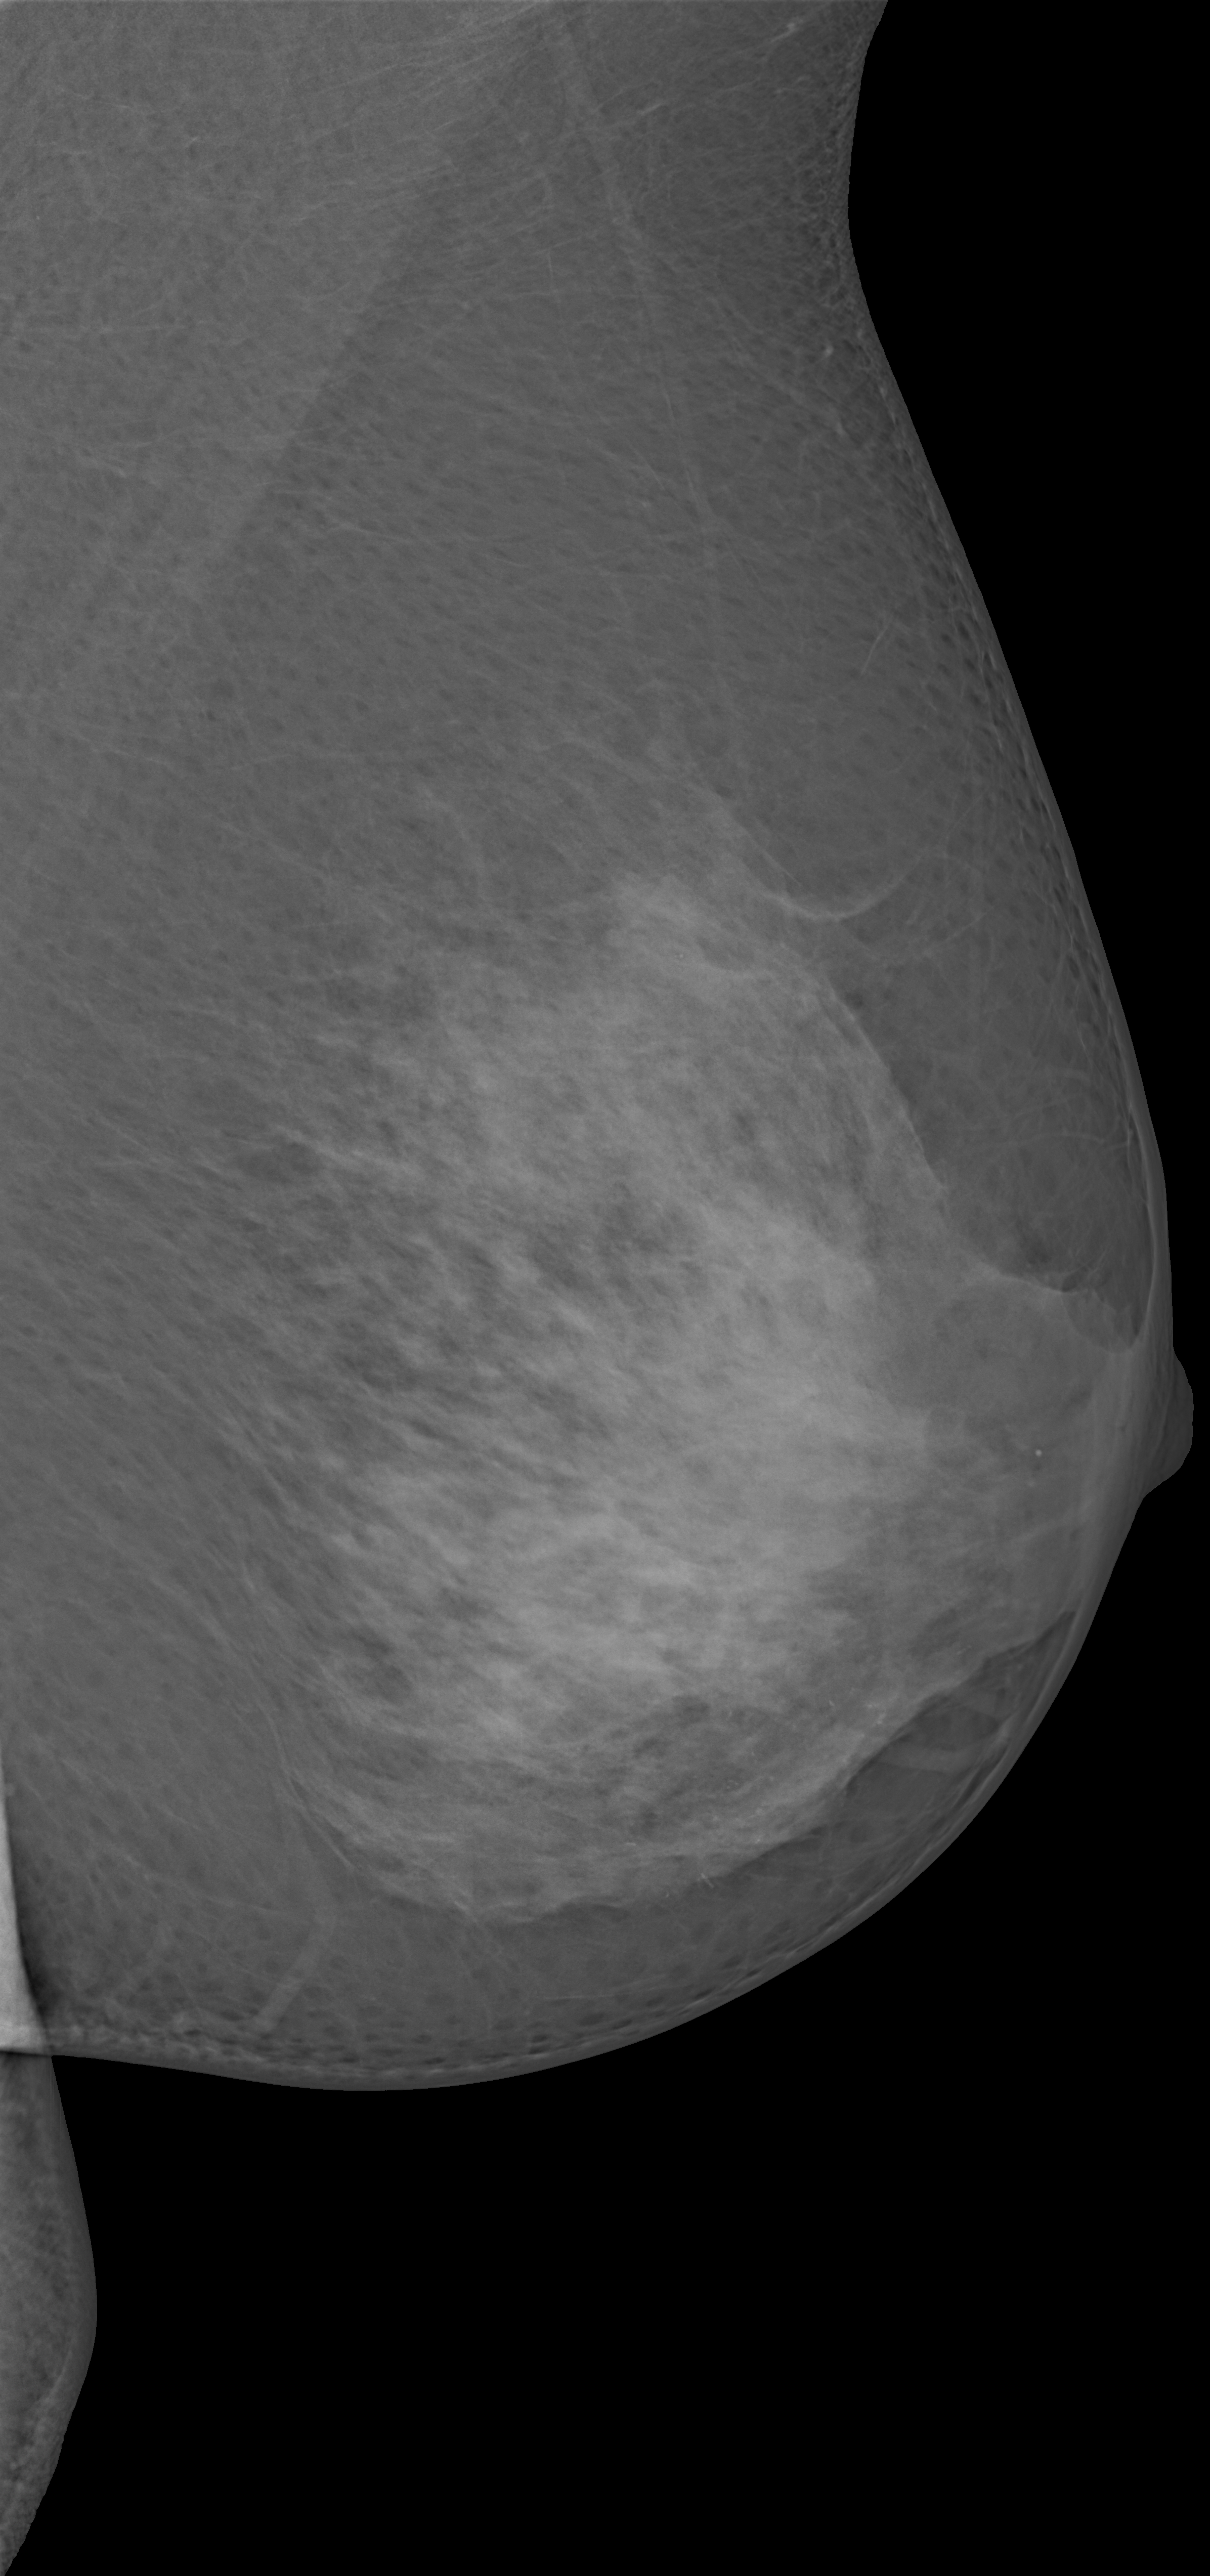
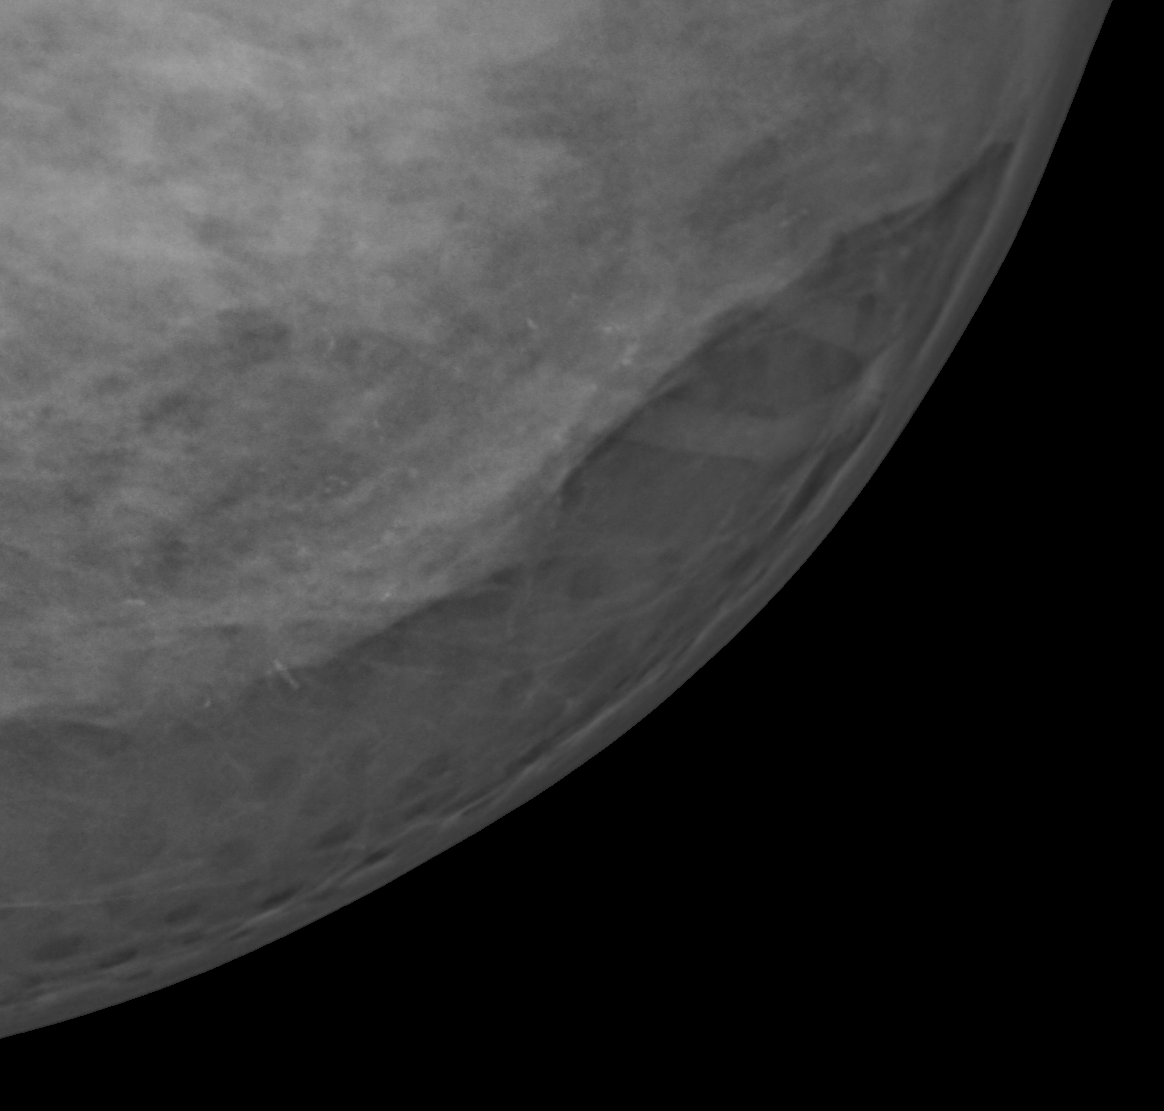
Digital mammography, left breast, MLO projection.
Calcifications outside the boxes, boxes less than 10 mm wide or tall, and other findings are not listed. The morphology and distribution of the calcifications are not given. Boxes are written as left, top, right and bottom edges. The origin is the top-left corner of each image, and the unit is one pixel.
Marked in image 1: calcifications, at (left=616, top=1687, right=902, bottom=1886).
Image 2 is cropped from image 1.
Calcifications are marked in image 2 (one box): (left=105, top=291, right=671, bottom=685).